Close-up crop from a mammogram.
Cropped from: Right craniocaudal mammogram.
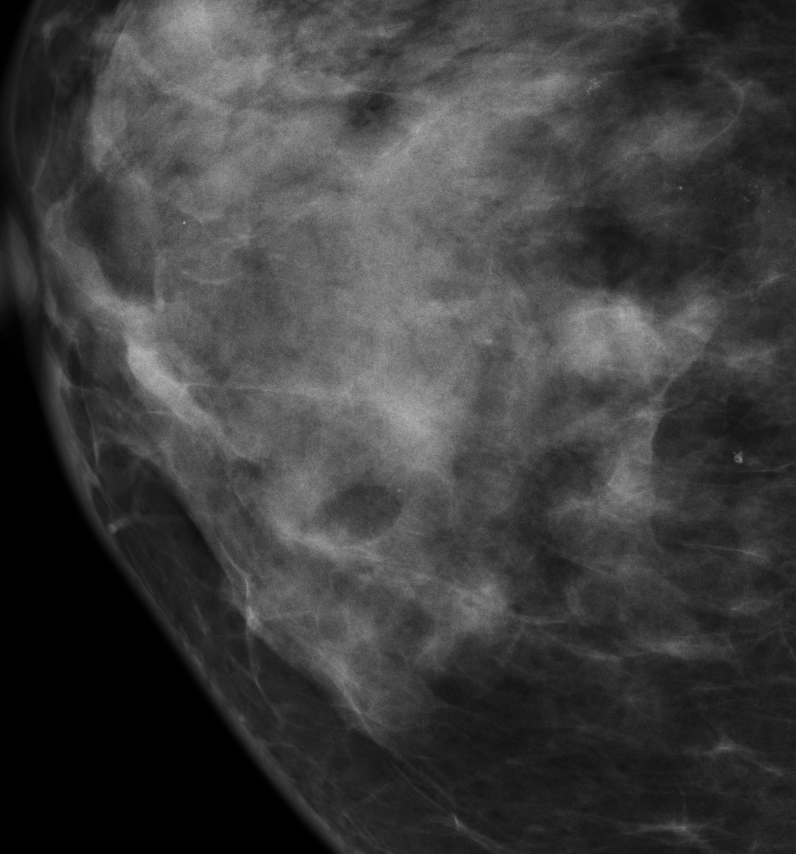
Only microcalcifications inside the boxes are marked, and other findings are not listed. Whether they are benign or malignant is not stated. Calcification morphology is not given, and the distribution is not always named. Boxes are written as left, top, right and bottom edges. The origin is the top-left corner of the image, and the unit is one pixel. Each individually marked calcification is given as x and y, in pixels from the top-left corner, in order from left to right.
The radiologists marked microcalcifications: {"left": 552, "top": 51, "right": 784, "bottom": 241}.
8 individual microcalcifications are marked: {"x": 590, "y": 88}, {"x": 595, "y": 83}, {"x": 680, "y": 187}, {"x": 714, "y": 199}, {"x": 747, "y": 200}, {"x": 752, "y": 192}, {"x": 756, "y": 186}, {"x": 768, "y": 211}.